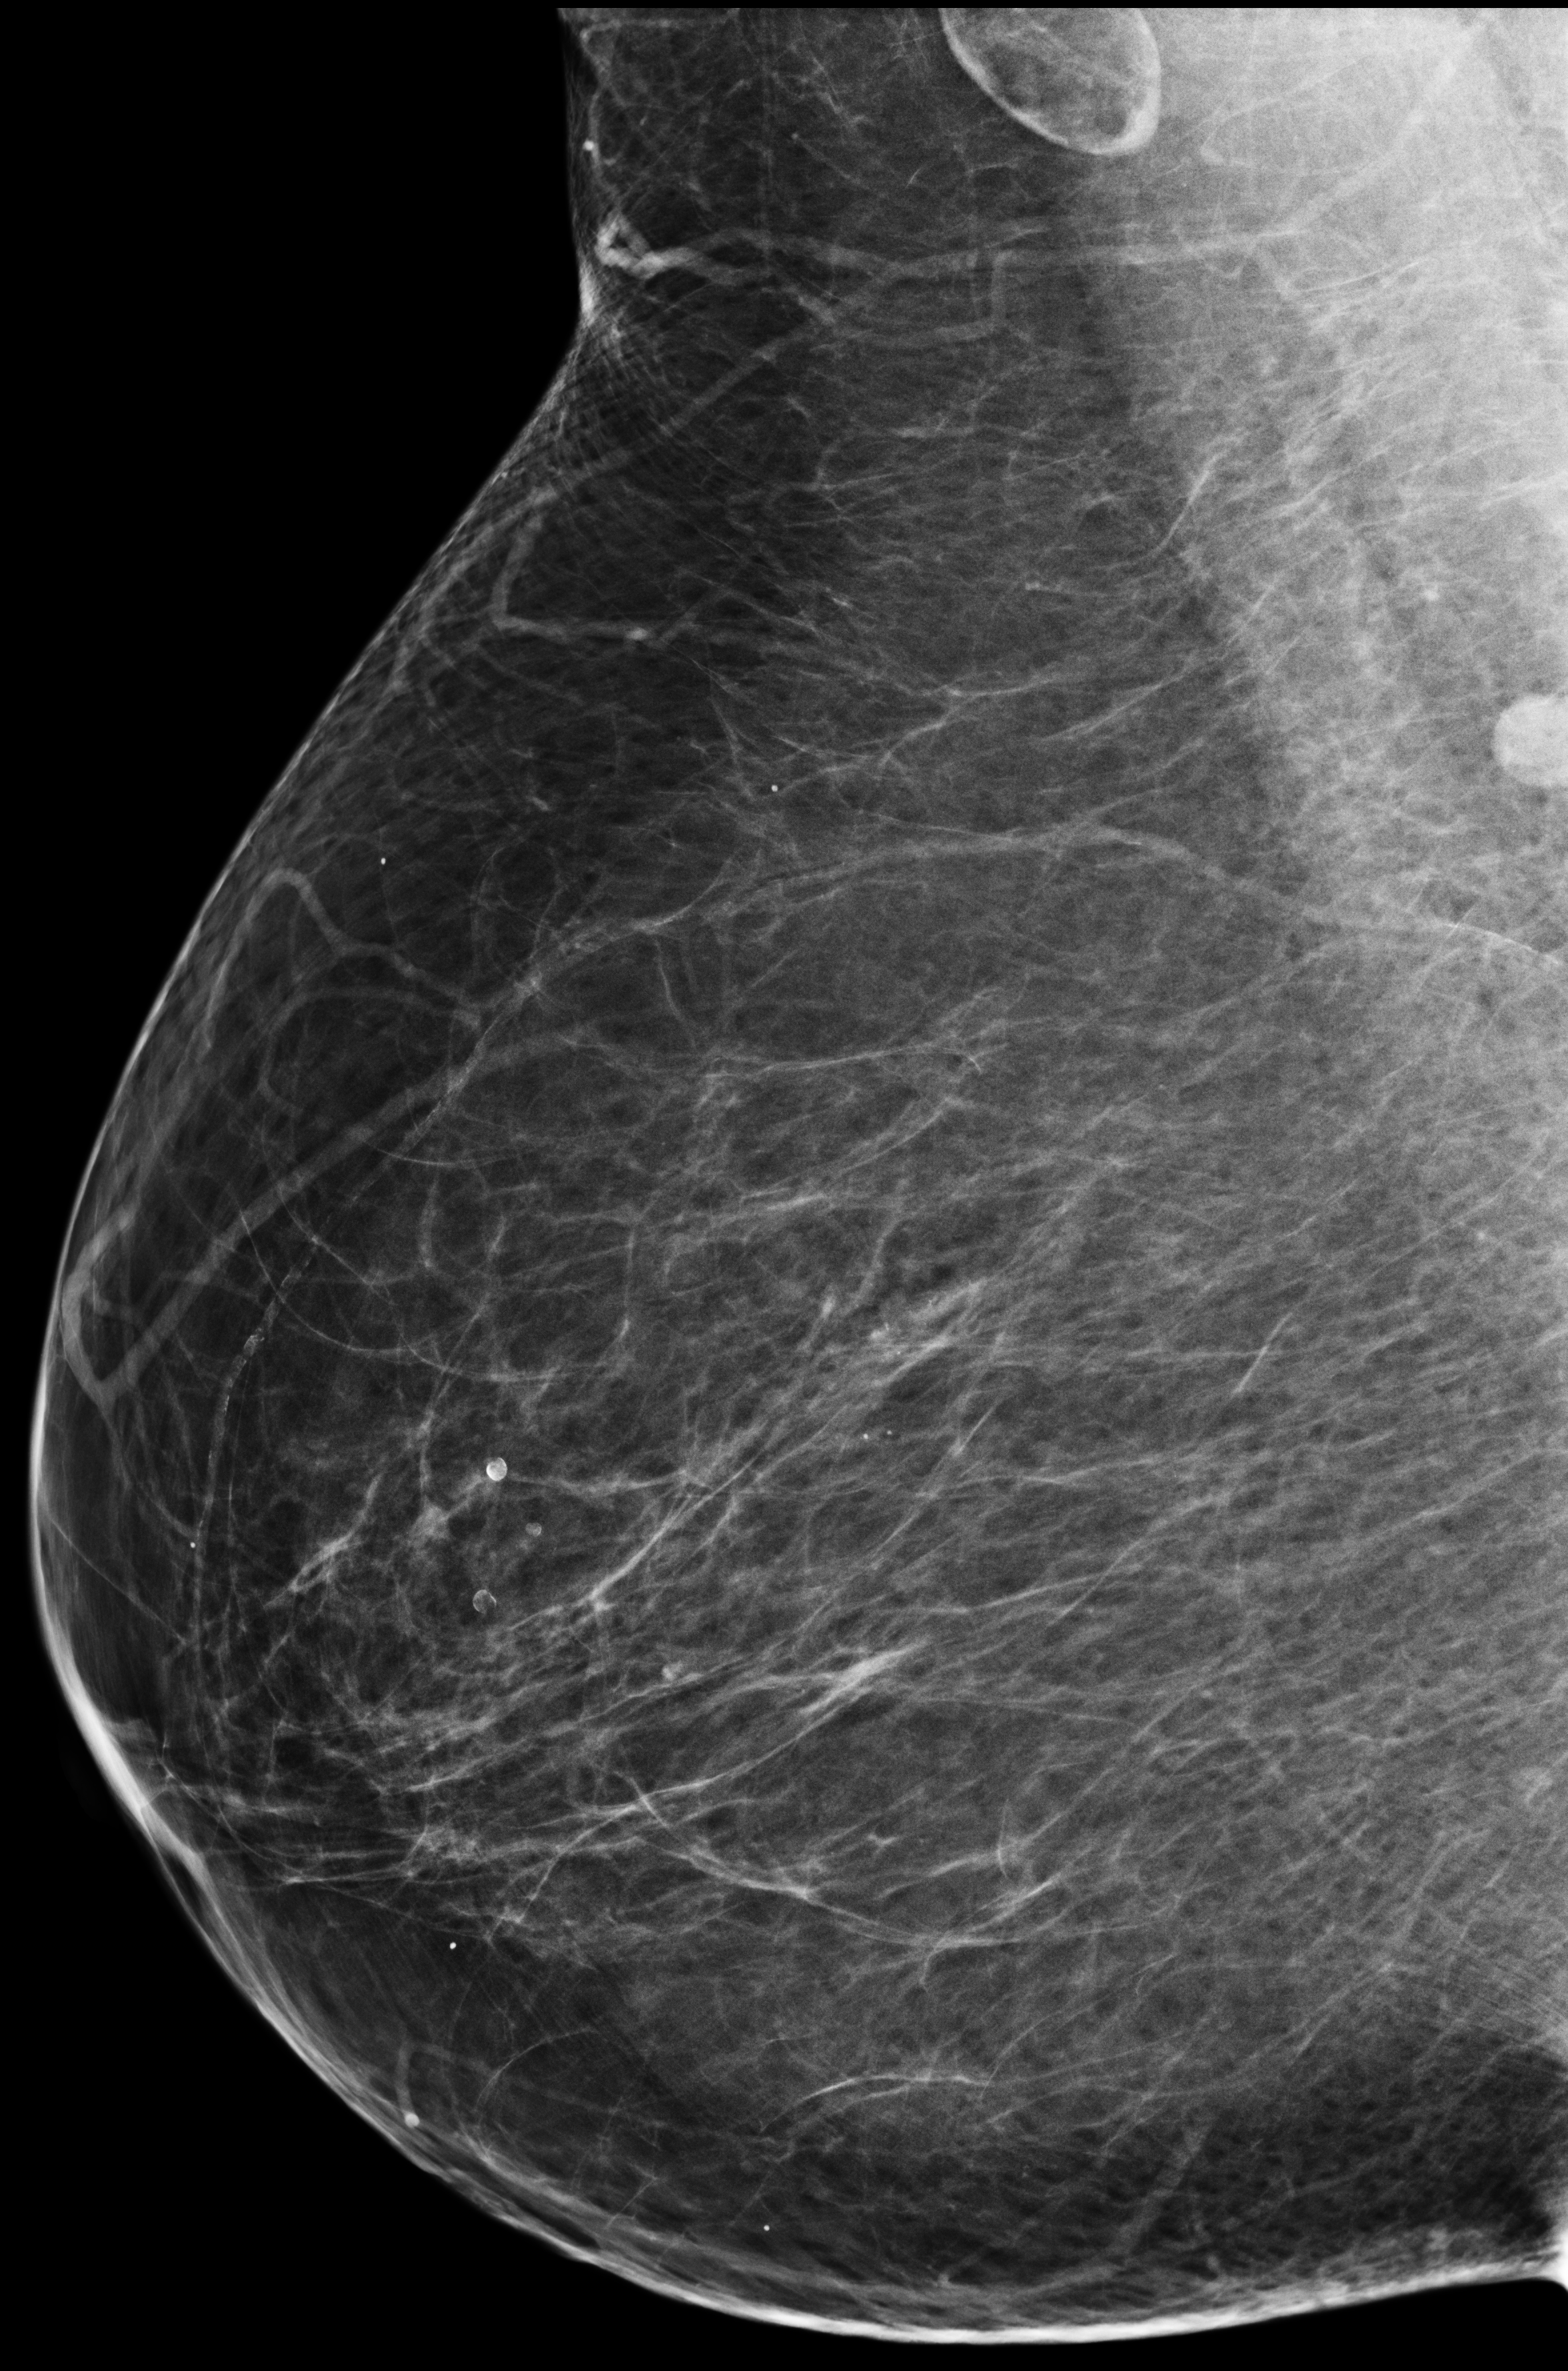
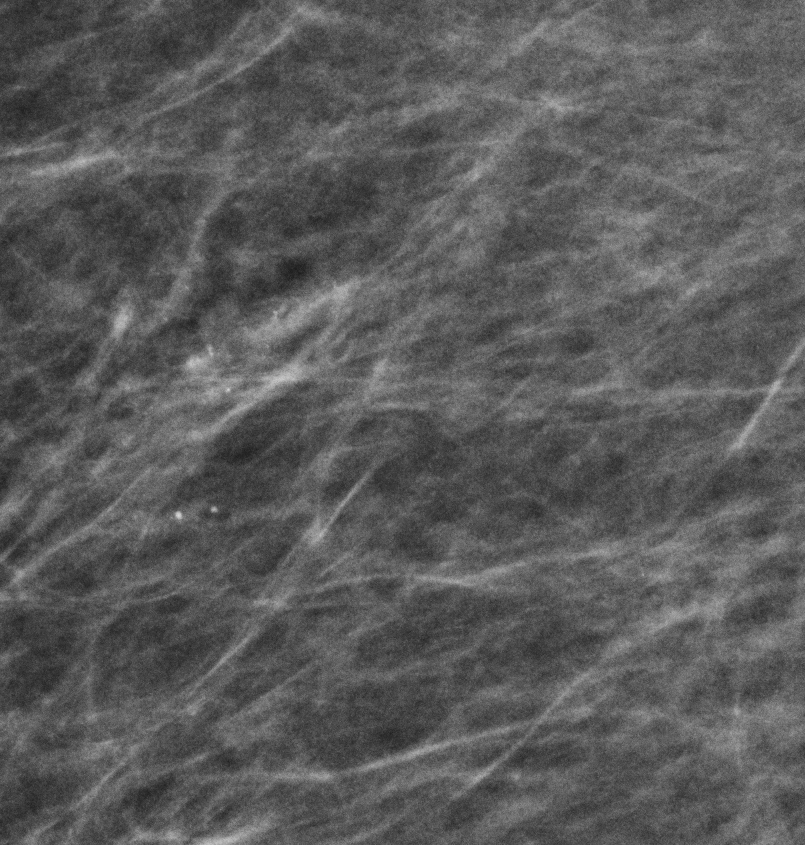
Mediolateral oblique (MLO) view, right breast, digital mammogram.
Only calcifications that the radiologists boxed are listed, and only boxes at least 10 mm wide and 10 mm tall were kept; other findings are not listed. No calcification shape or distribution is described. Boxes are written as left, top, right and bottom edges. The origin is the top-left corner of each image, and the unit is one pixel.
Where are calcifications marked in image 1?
The radiologists marked microcalcifications in image 1: (left=793, top=1262, right=1018, bottom=1404).
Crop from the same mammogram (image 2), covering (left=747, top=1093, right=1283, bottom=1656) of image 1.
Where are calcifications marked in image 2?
Microcalcifications are marked in image 2 (one box): (left=69, top=253, right=407, bottom=466).